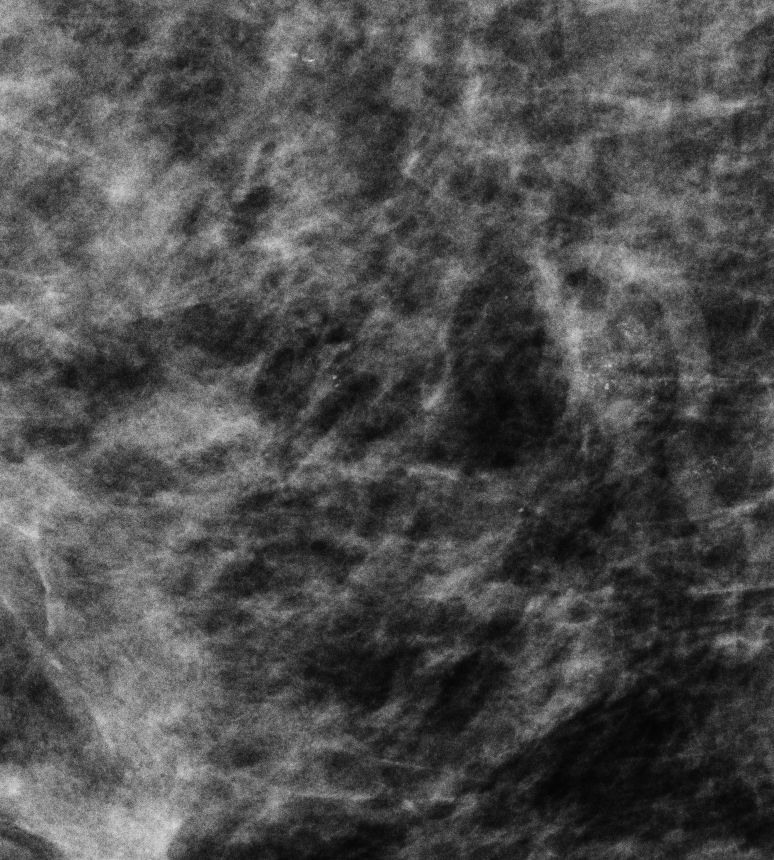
Close-up crop from a mammogram.
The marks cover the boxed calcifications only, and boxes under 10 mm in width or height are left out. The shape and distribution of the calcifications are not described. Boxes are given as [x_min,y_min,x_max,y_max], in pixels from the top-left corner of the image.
In the image, one box marks microcalcifications, at [474,273,742,548].